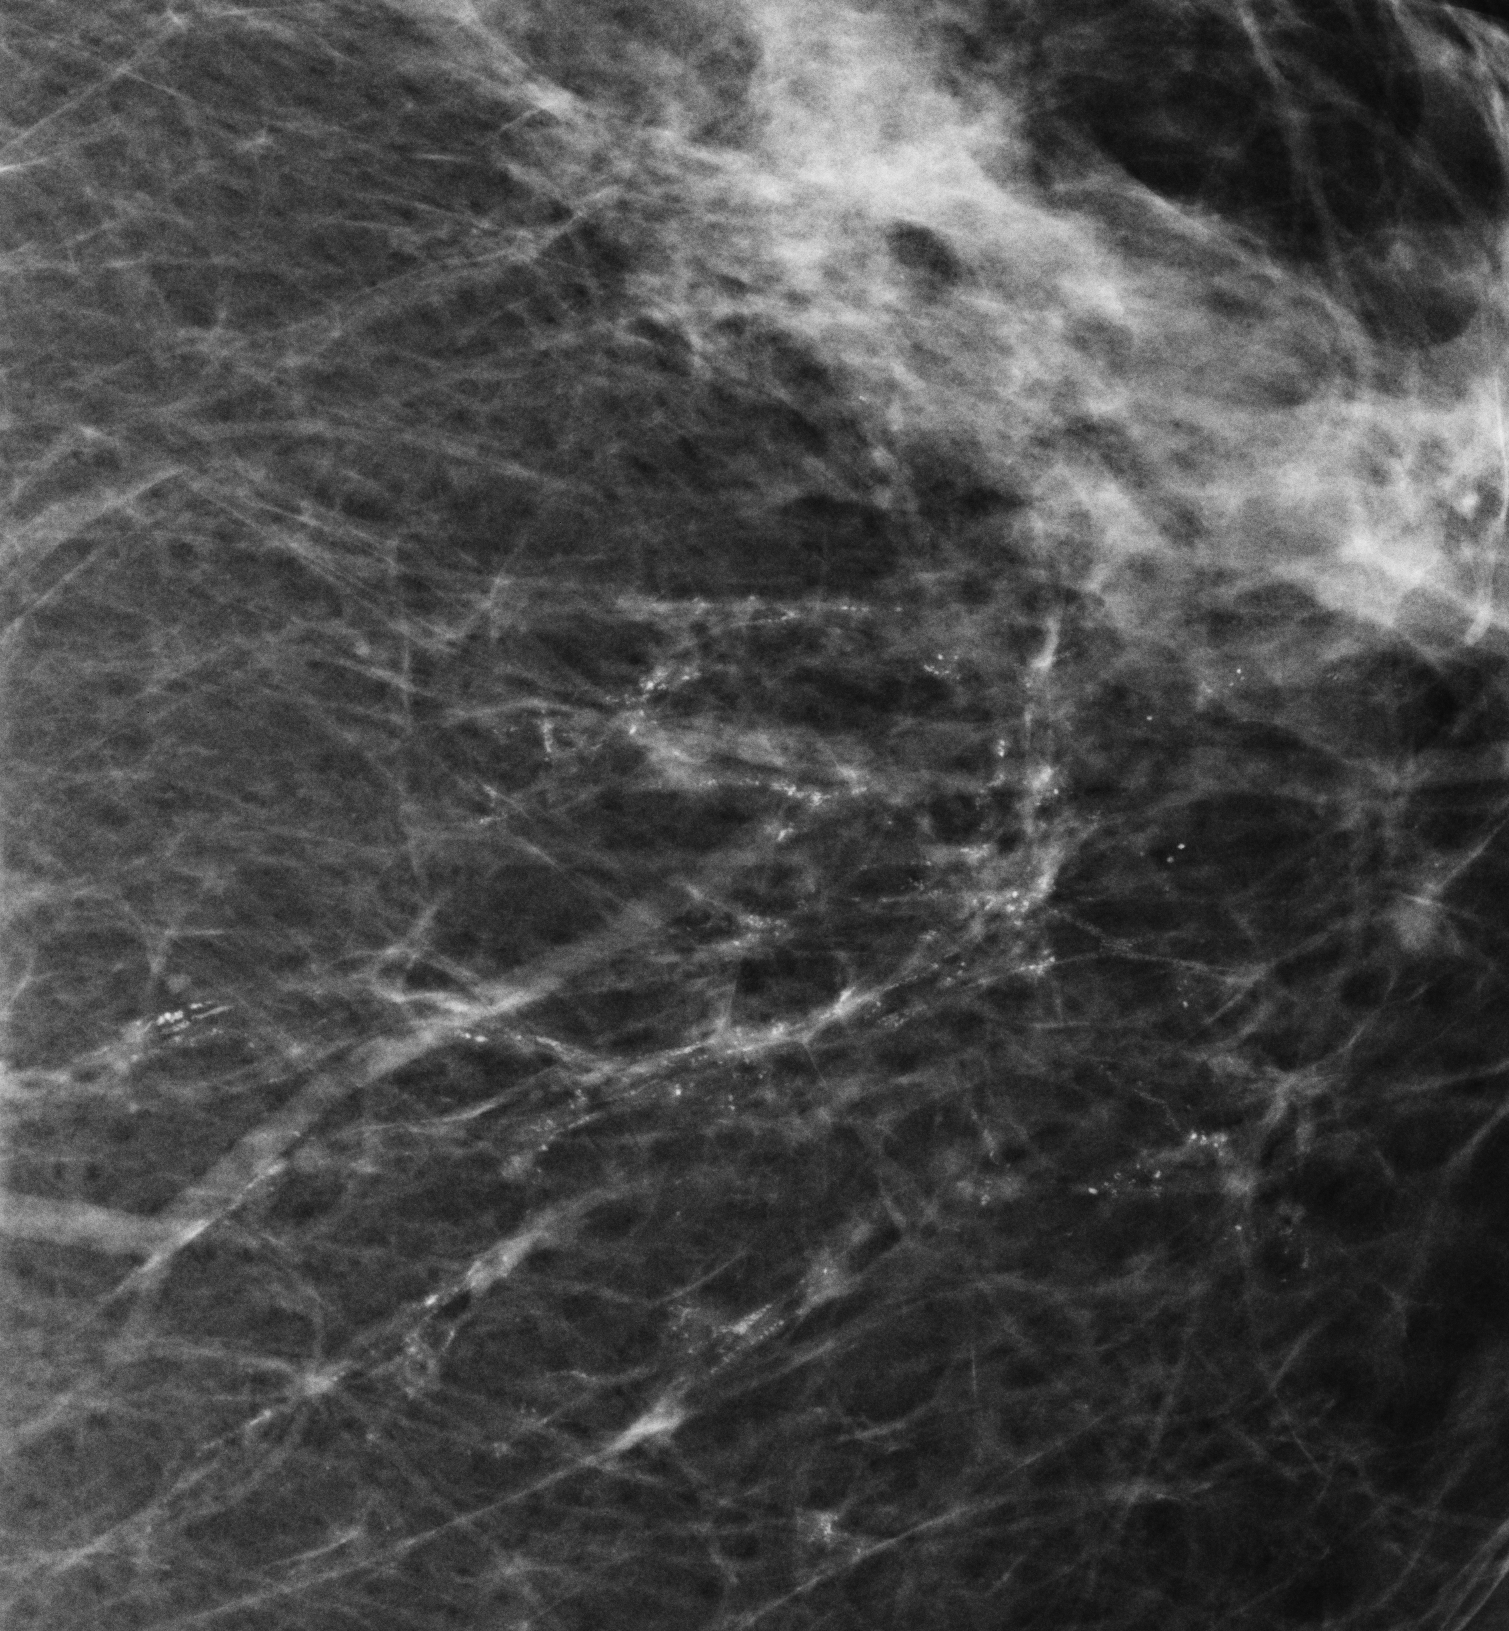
This image is cropped from a mammogram.
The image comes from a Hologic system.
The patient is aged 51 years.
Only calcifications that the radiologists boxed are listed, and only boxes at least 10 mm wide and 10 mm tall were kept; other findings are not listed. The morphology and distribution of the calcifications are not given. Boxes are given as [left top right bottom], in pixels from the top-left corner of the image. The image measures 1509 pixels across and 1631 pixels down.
Marked microcalcifications: [47 858 305 1319]; [833 552 1259 1054]